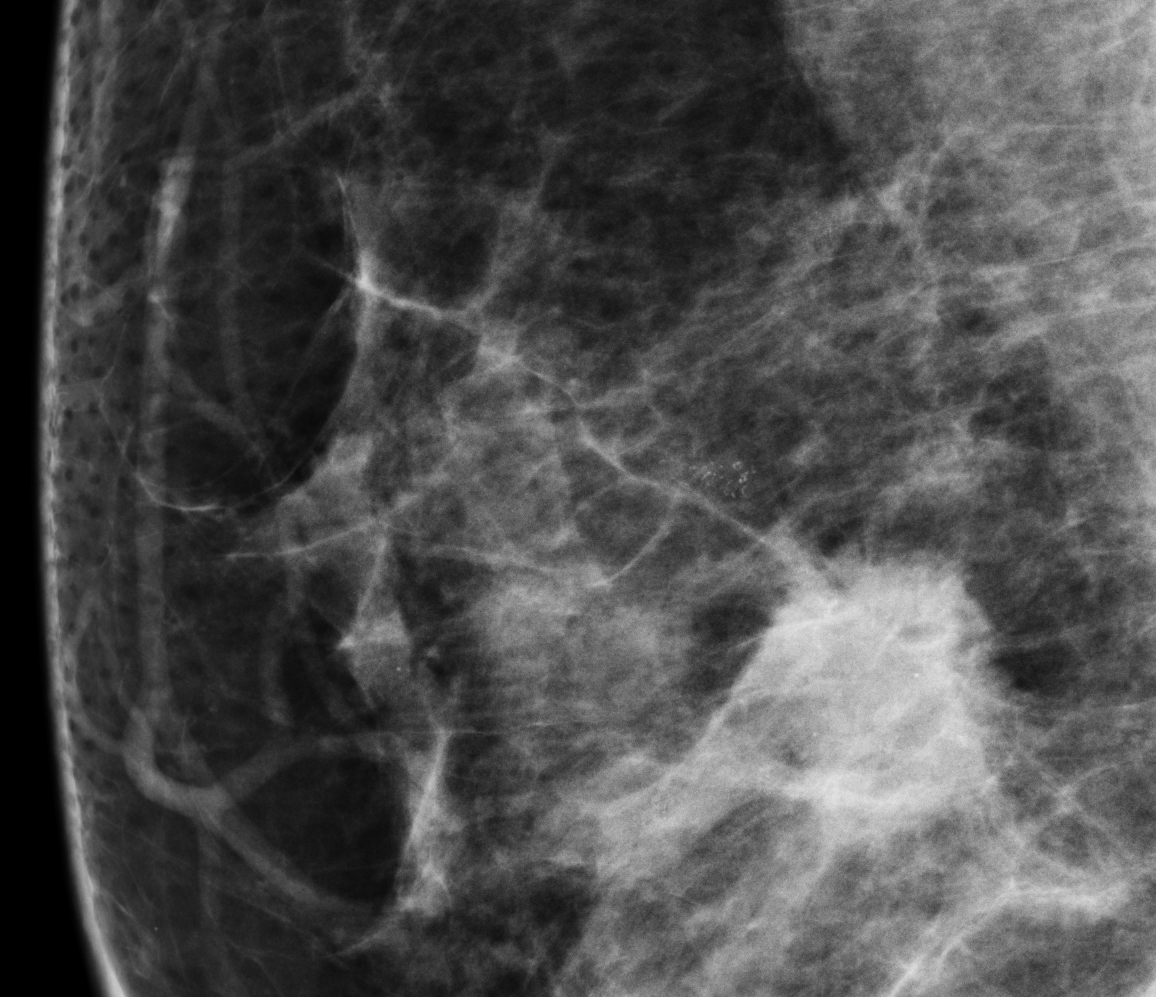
This image is cropped from a mammogram.
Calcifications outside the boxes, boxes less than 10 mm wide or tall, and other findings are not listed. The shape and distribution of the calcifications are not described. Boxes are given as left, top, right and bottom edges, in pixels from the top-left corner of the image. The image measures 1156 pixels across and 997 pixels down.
In the image, one box marks microcalcifications, at {"left": 660, "top": 412, "right": 1064, "bottom": 842}.